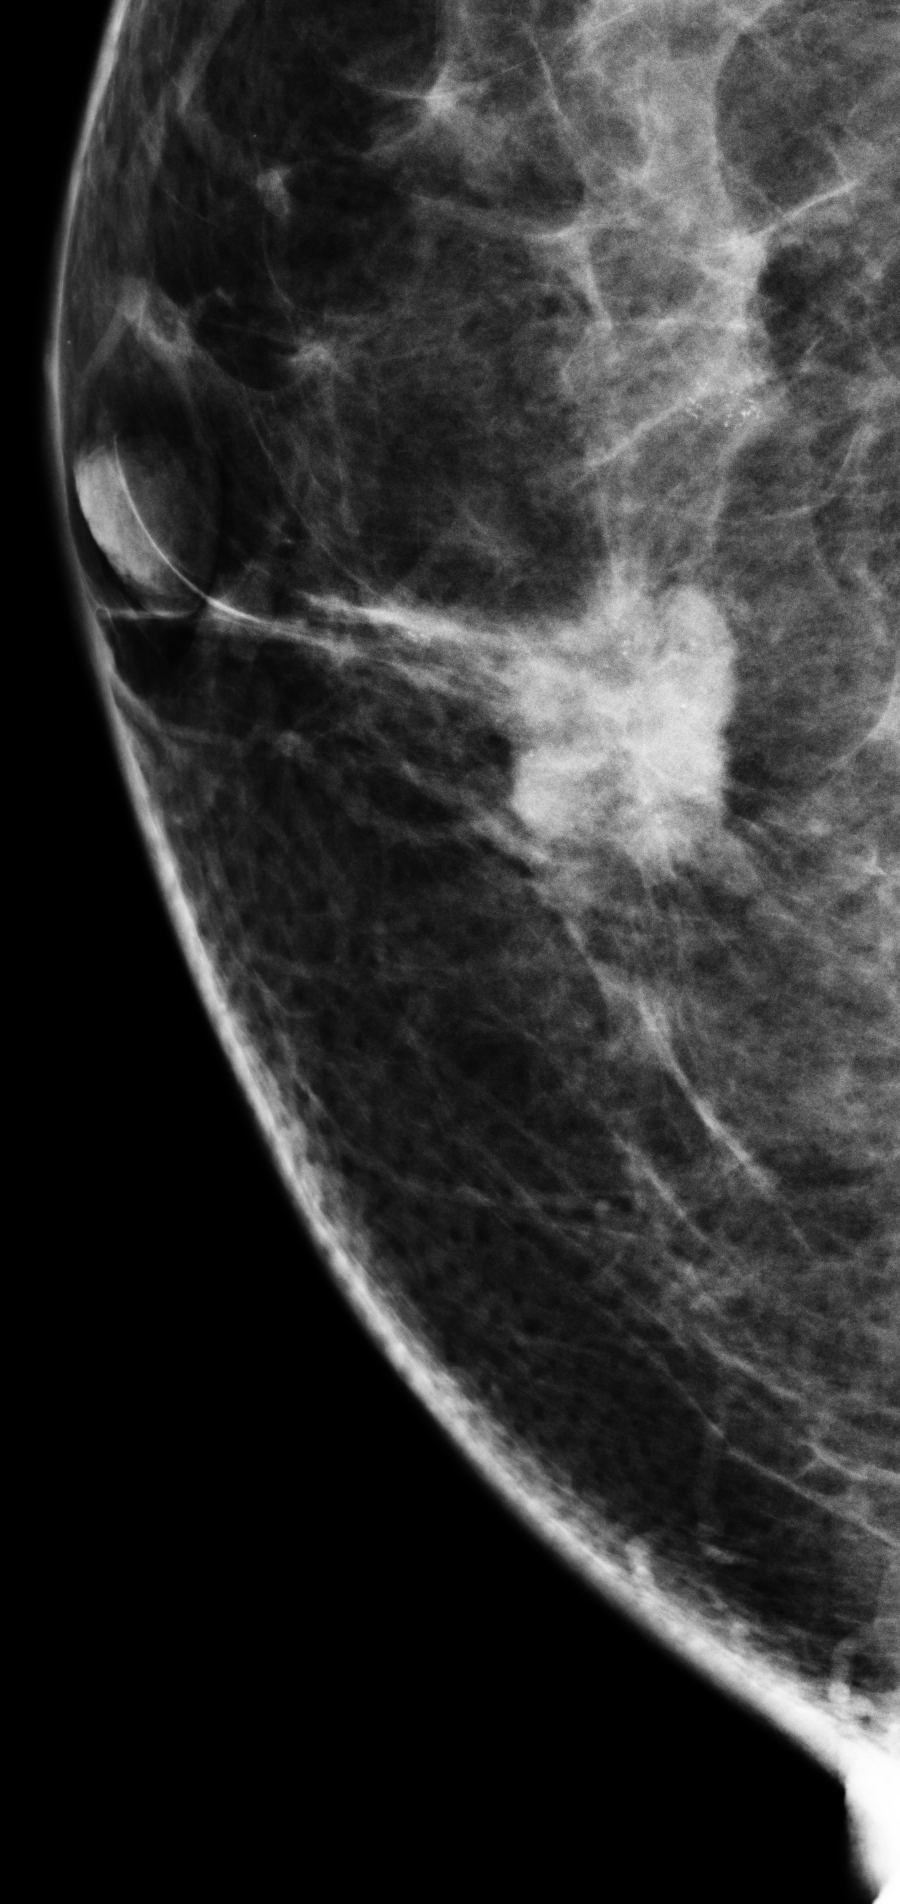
This image is cropped from a mammogram.
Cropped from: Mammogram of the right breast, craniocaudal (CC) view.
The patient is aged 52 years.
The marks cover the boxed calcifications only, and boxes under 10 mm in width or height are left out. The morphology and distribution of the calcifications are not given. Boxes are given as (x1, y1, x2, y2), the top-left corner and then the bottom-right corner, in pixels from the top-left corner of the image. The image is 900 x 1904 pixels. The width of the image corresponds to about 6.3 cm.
Marked microcalcifications: (491, 335, 832, 882)
Box size (width x height): about 24 x 38 mm